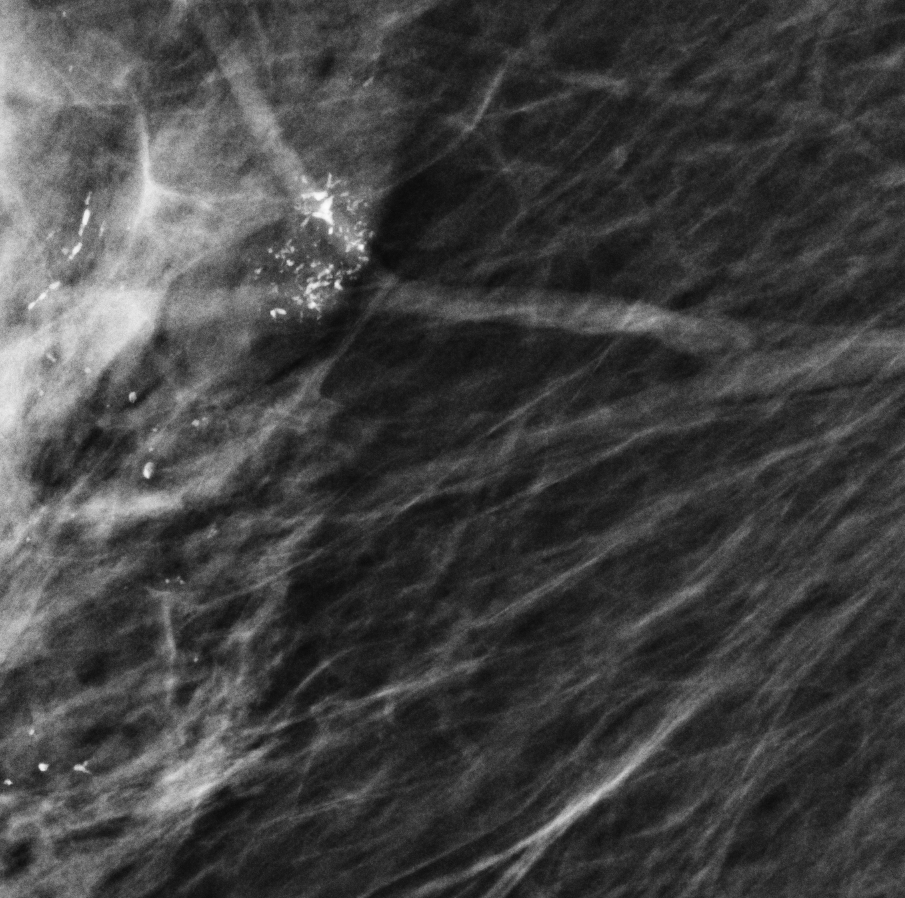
Cropped detail of a digital mammogram.
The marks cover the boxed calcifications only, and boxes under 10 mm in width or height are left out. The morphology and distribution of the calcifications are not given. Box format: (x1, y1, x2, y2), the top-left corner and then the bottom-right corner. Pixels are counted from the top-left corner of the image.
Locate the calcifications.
The radiologists marked calcifications: (228, 113, 413, 351).